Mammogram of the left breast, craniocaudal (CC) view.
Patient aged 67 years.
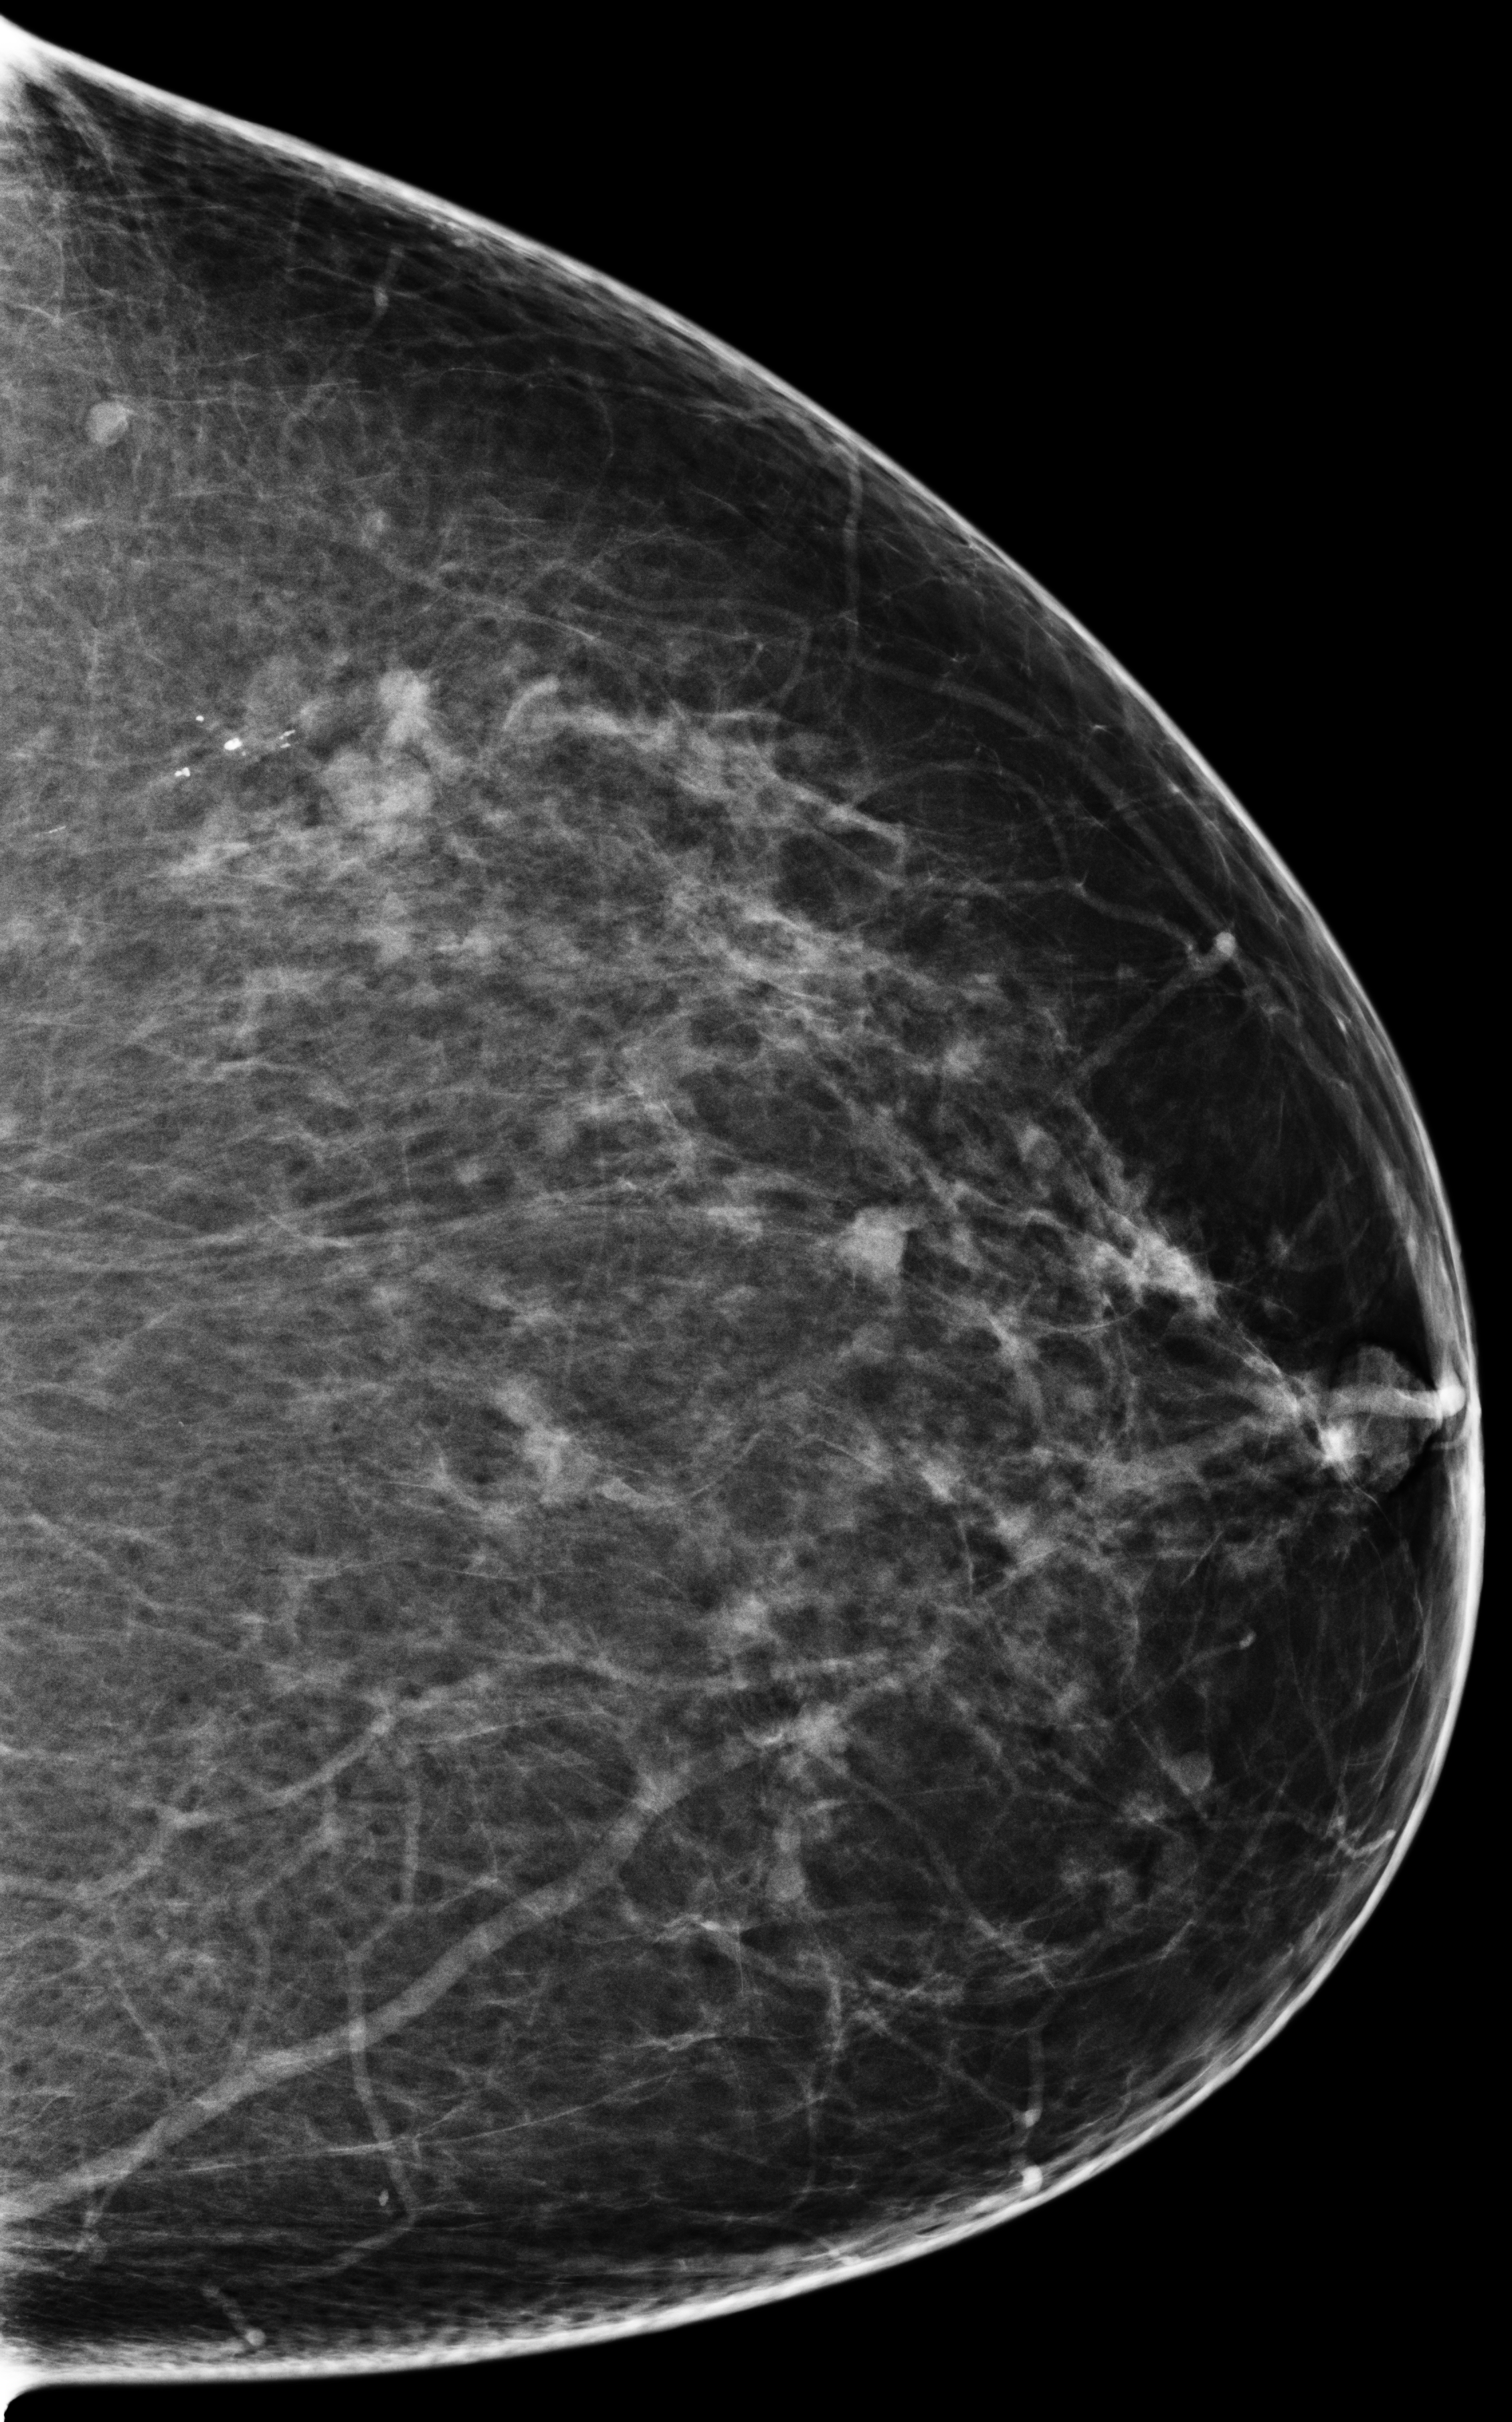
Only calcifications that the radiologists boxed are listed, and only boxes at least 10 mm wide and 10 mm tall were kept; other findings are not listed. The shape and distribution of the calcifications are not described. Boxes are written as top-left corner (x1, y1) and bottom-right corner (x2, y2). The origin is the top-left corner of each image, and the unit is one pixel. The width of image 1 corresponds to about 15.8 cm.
{"image": 1, "finding": "calcifications", "boxes": [{"x1": 29, "y1": 659, "x2": 464, "y2": 869}], "box_sizes": ["46 x 22 mm"]}
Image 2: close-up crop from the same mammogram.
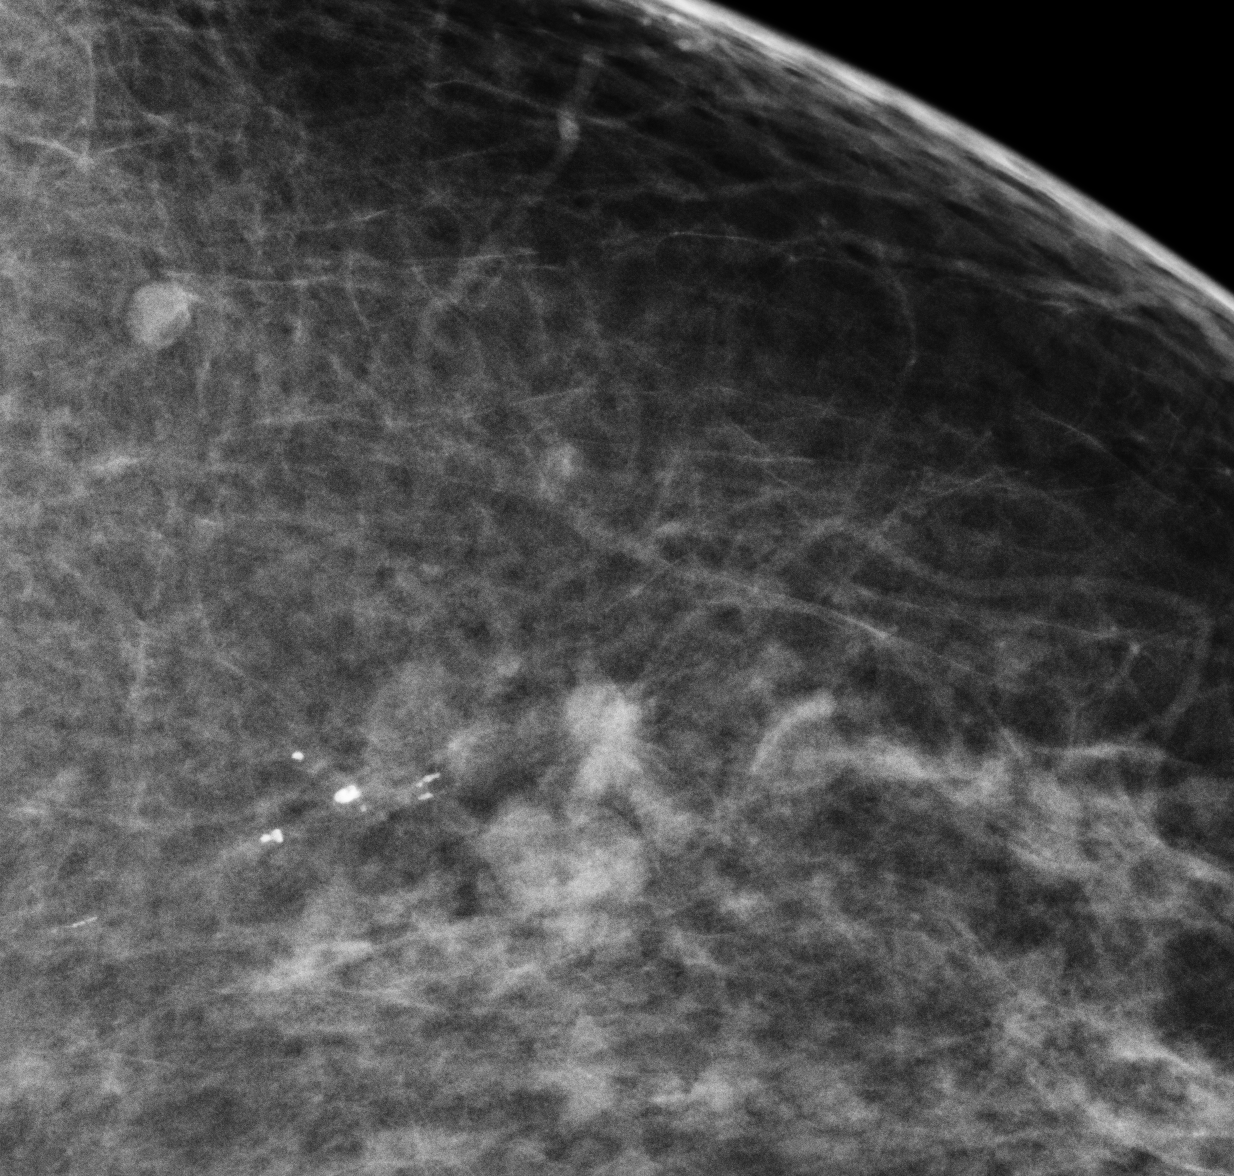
{"image": 2, "finding": "calcifications", "boxes": [{"x1": 43, "y1": 667, "x2": 693, "y2": 981}]}